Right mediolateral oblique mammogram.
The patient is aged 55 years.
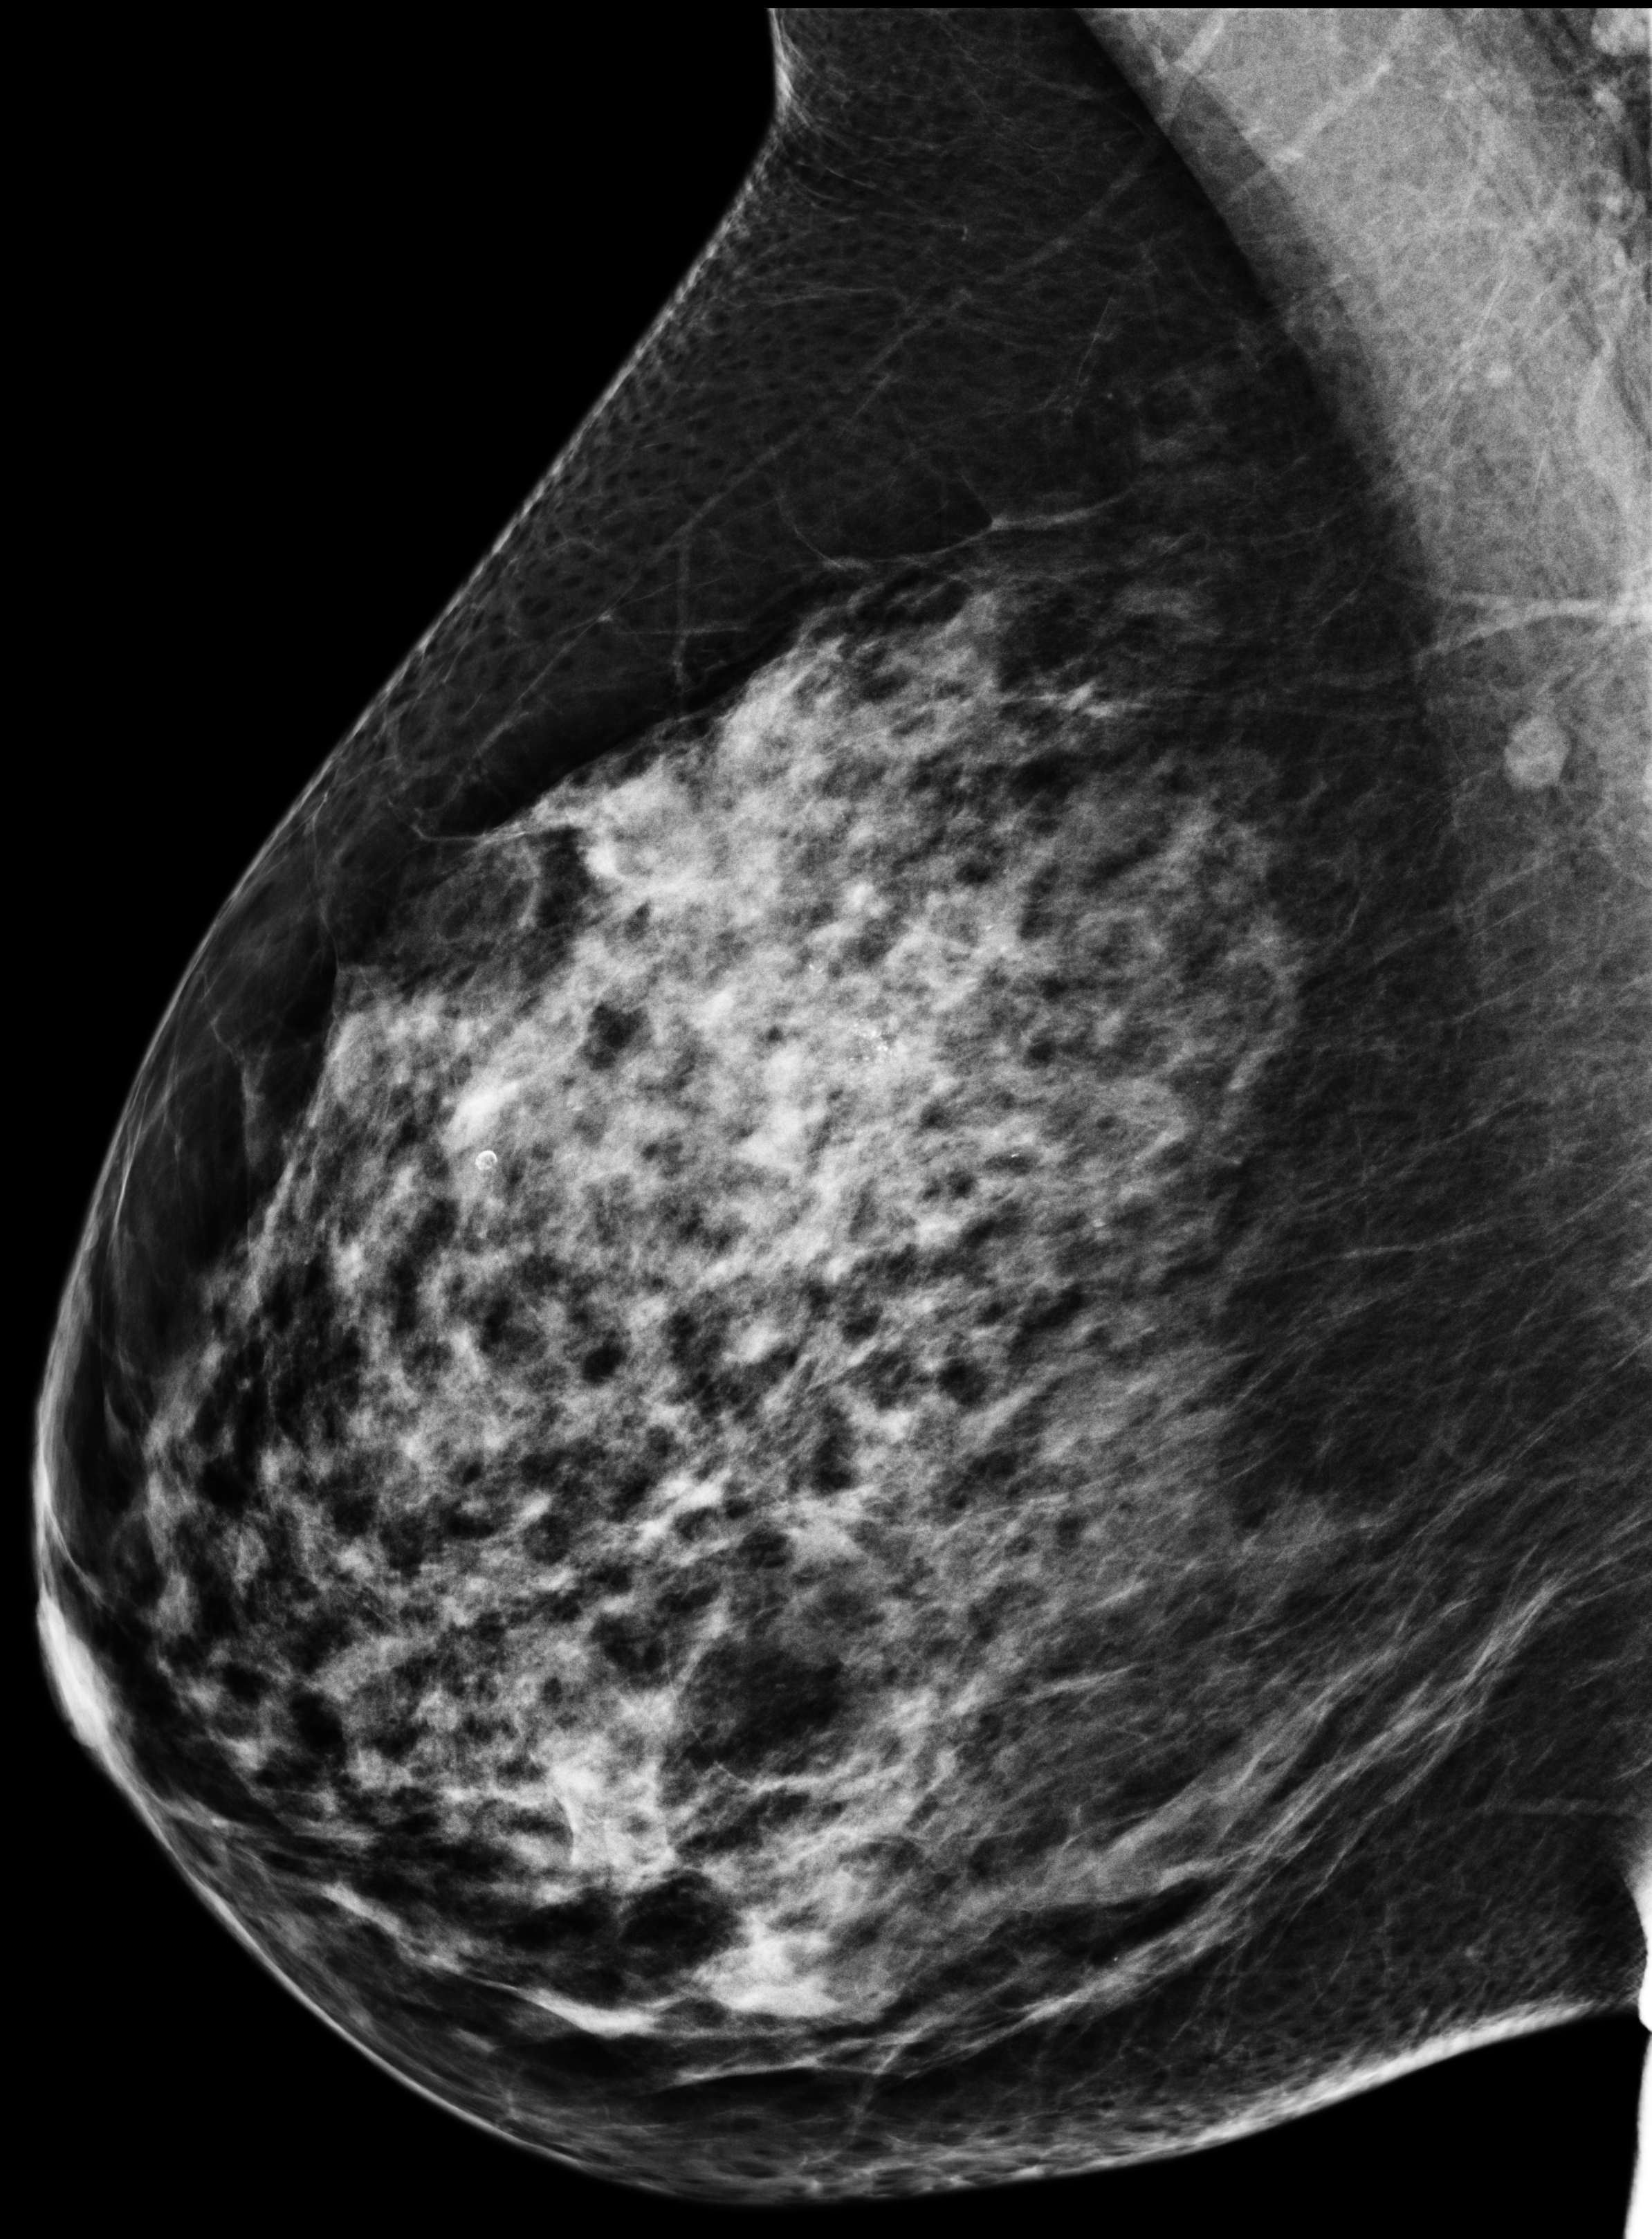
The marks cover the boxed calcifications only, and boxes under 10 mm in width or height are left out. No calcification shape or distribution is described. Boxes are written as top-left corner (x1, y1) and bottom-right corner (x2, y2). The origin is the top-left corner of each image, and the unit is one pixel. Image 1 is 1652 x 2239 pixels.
Marked microcalcifications in image 1: (x1=776, y1=952, x2=931, y2=1084)
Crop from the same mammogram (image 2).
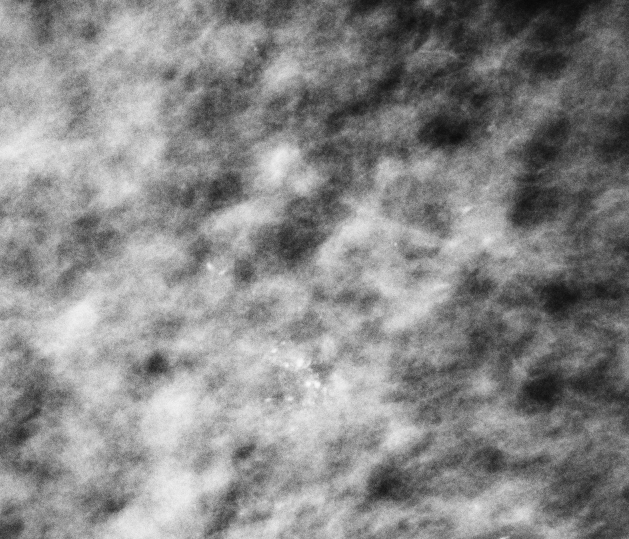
Marked microcalcifications in image 2: (x1=159, y1=245, x2=383, y2=435)